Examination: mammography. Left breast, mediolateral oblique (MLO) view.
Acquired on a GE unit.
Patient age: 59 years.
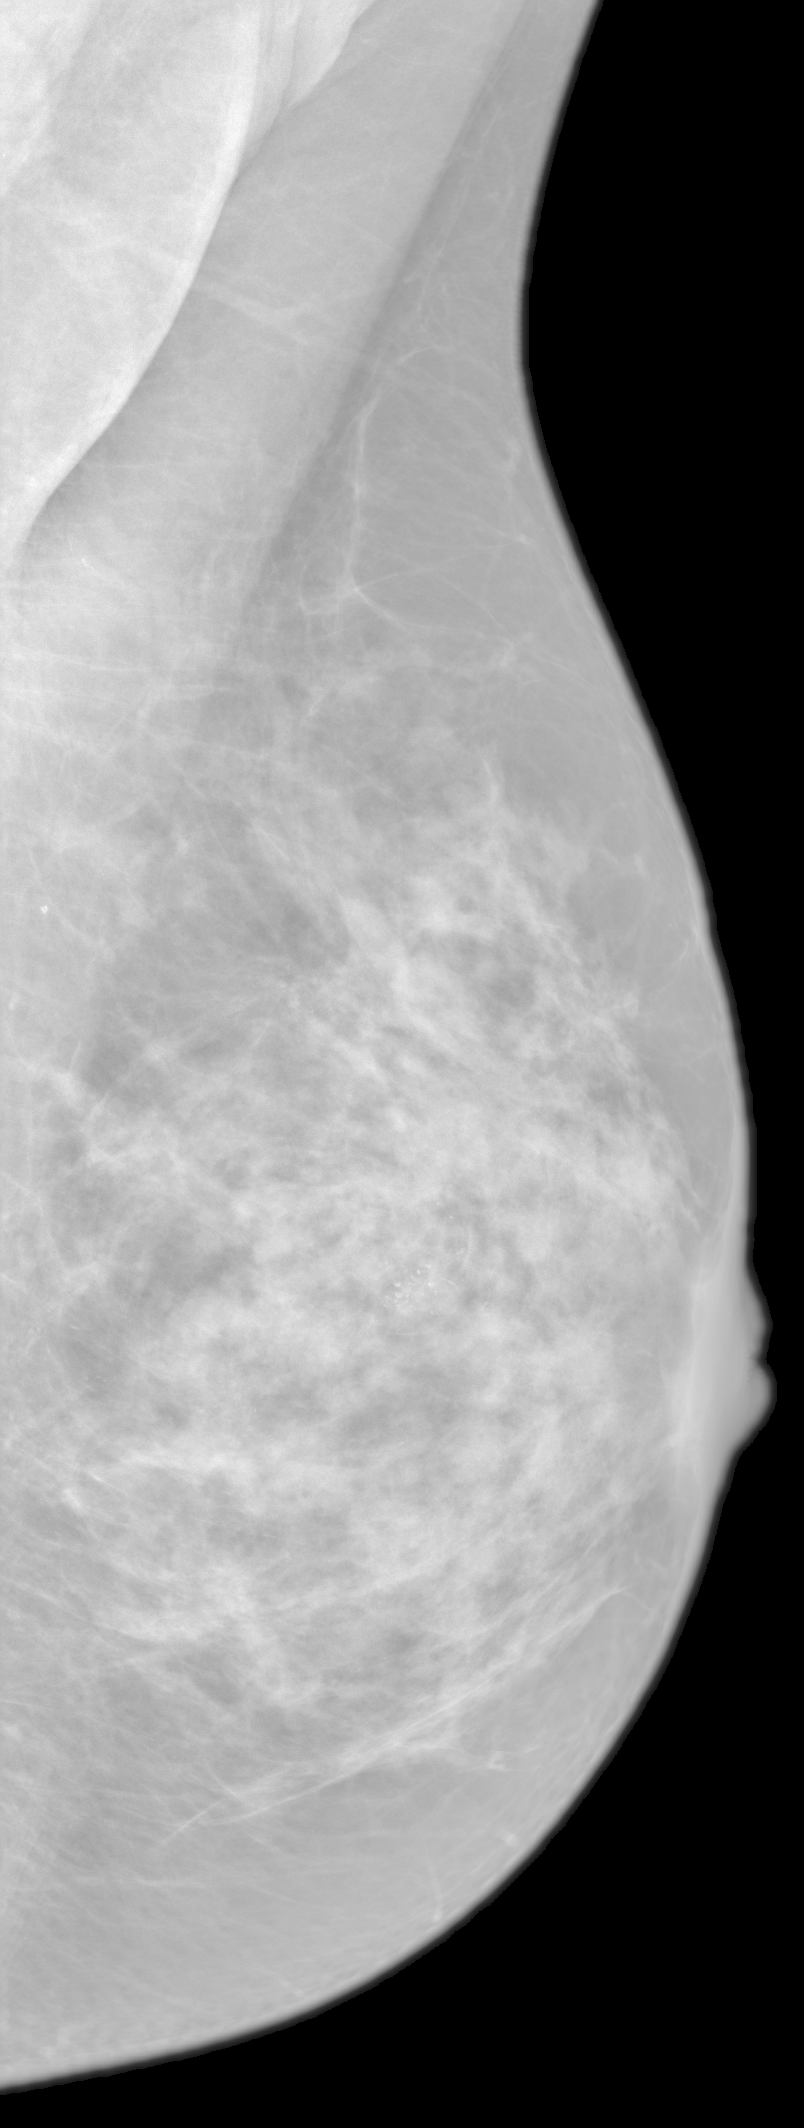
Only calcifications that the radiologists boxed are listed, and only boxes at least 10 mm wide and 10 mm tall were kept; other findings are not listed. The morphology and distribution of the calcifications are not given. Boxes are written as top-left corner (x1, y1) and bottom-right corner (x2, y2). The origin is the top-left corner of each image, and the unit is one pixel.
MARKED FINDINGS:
Microcalcifications are marked in image 1 (one box): (x1=373, y1=1237, x2=480, y2=1349).
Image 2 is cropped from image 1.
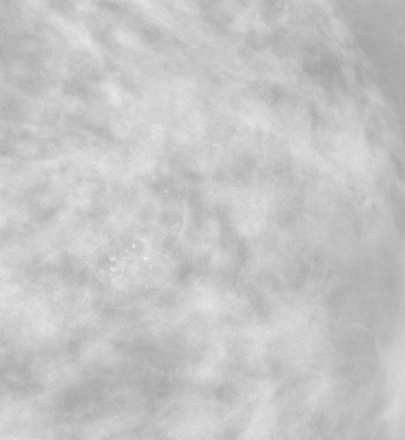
In image 2, one box marks microcalcifications, at (x1=88, y1=211, x2=195, y2=323).